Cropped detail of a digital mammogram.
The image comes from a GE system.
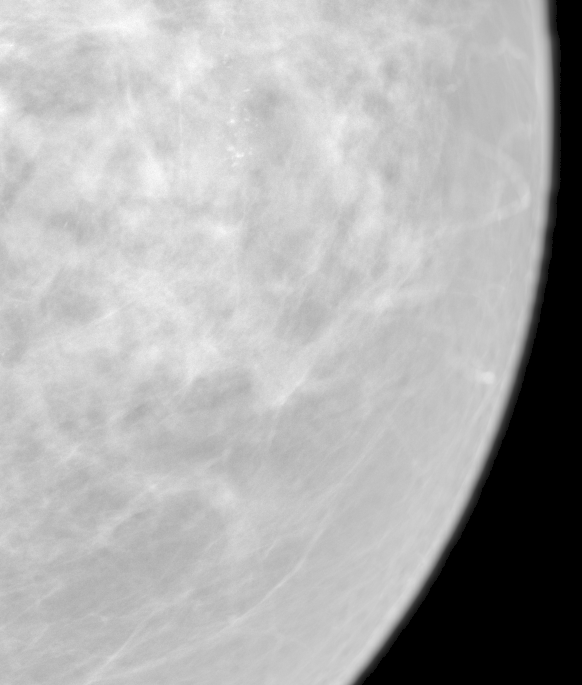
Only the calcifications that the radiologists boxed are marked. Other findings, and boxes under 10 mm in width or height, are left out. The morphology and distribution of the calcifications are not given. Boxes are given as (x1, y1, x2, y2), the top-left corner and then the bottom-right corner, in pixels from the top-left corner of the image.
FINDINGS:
The radiologists marked calcifications: (173, 80, 282, 202).